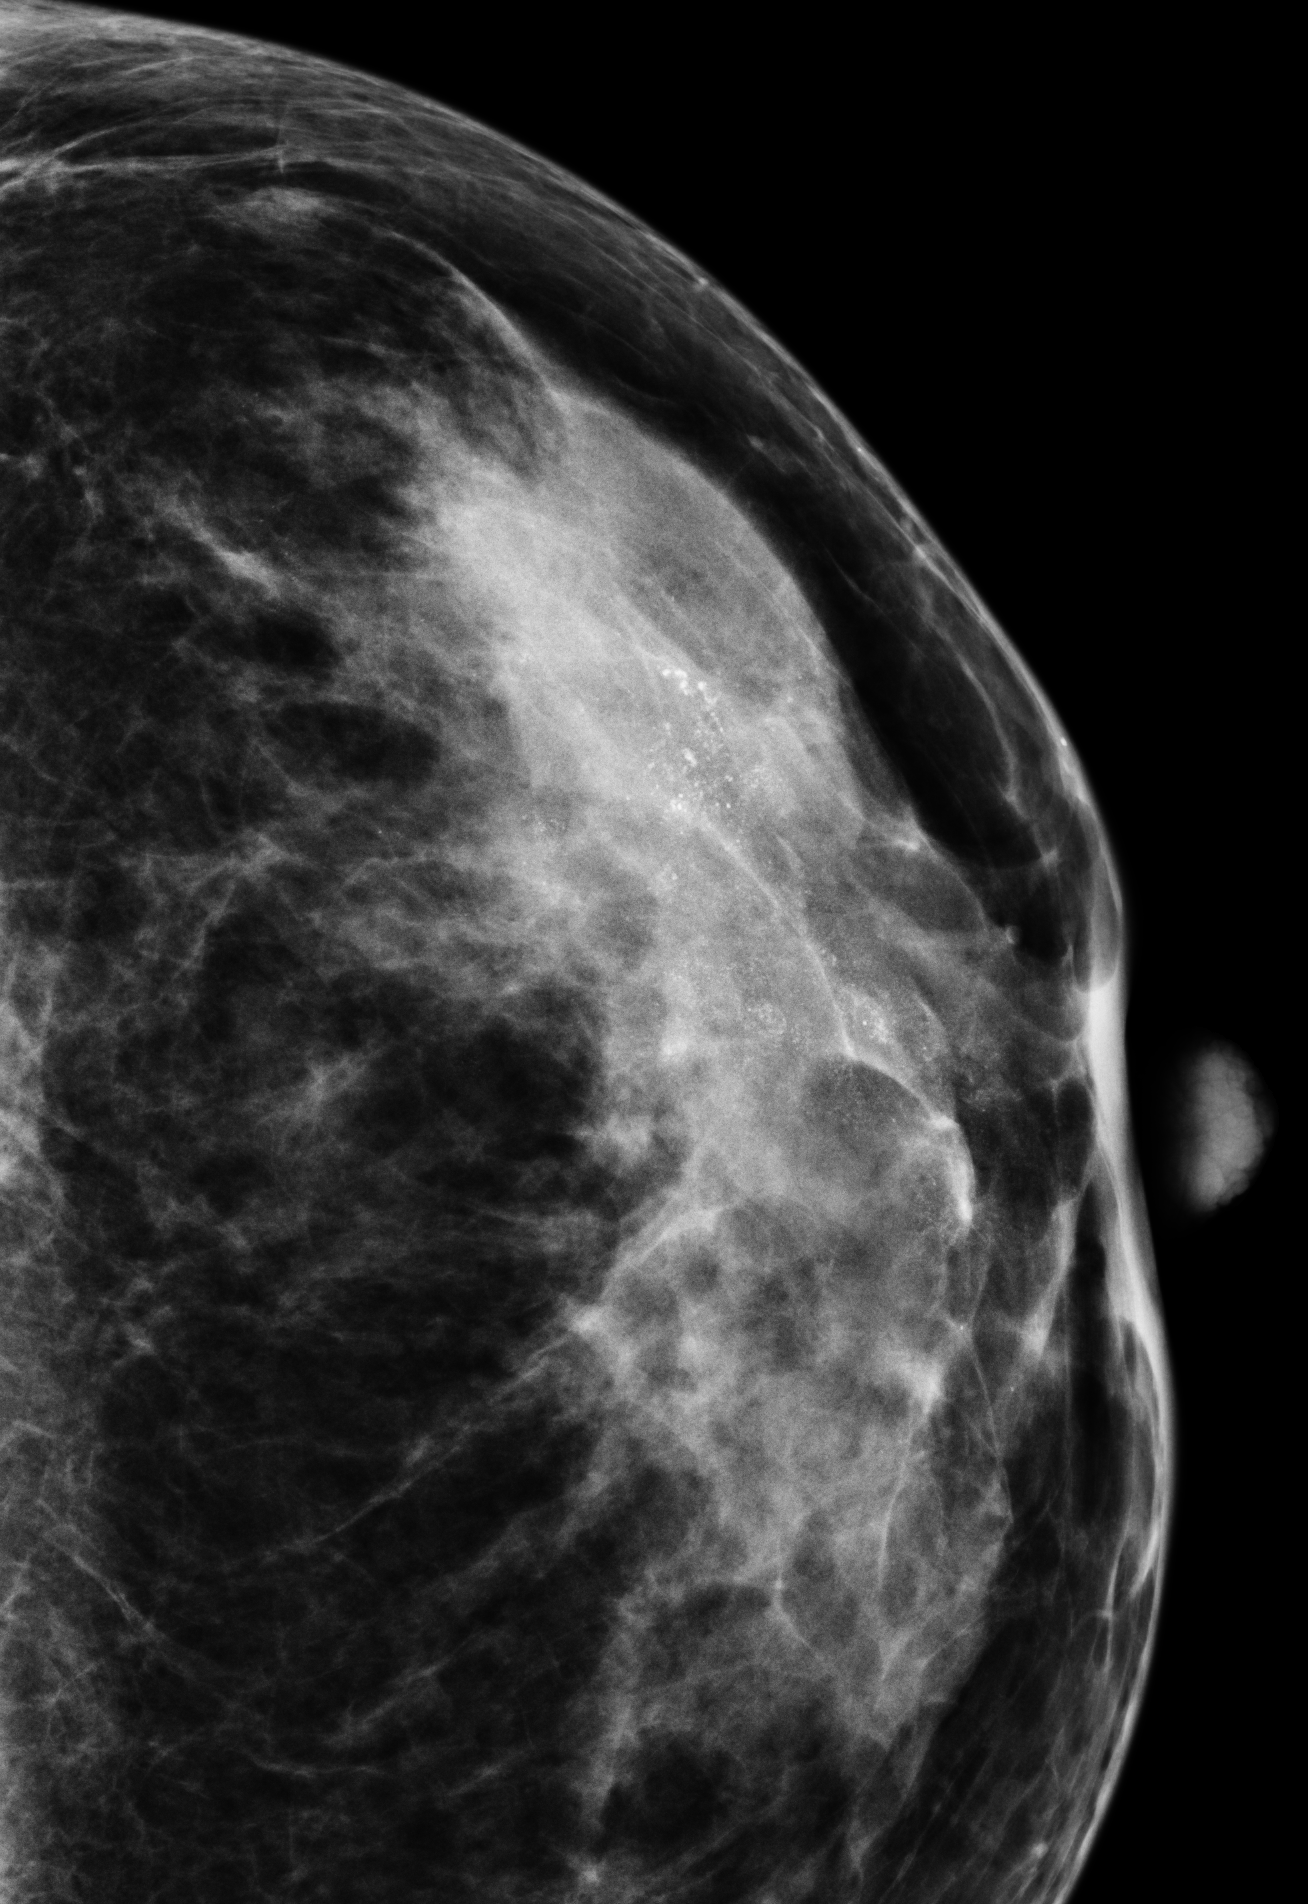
This image is cropped from a mammogram.
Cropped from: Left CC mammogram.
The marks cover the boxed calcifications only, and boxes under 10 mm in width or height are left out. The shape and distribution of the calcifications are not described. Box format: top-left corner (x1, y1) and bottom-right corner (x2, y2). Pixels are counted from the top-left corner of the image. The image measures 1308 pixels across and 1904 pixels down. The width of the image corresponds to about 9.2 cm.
Marked microcalcifications: {"x1": 530, "y1": 636, "x2": 1047, "y2": 1177}
Box size (width x height): about 36 x 38 mm